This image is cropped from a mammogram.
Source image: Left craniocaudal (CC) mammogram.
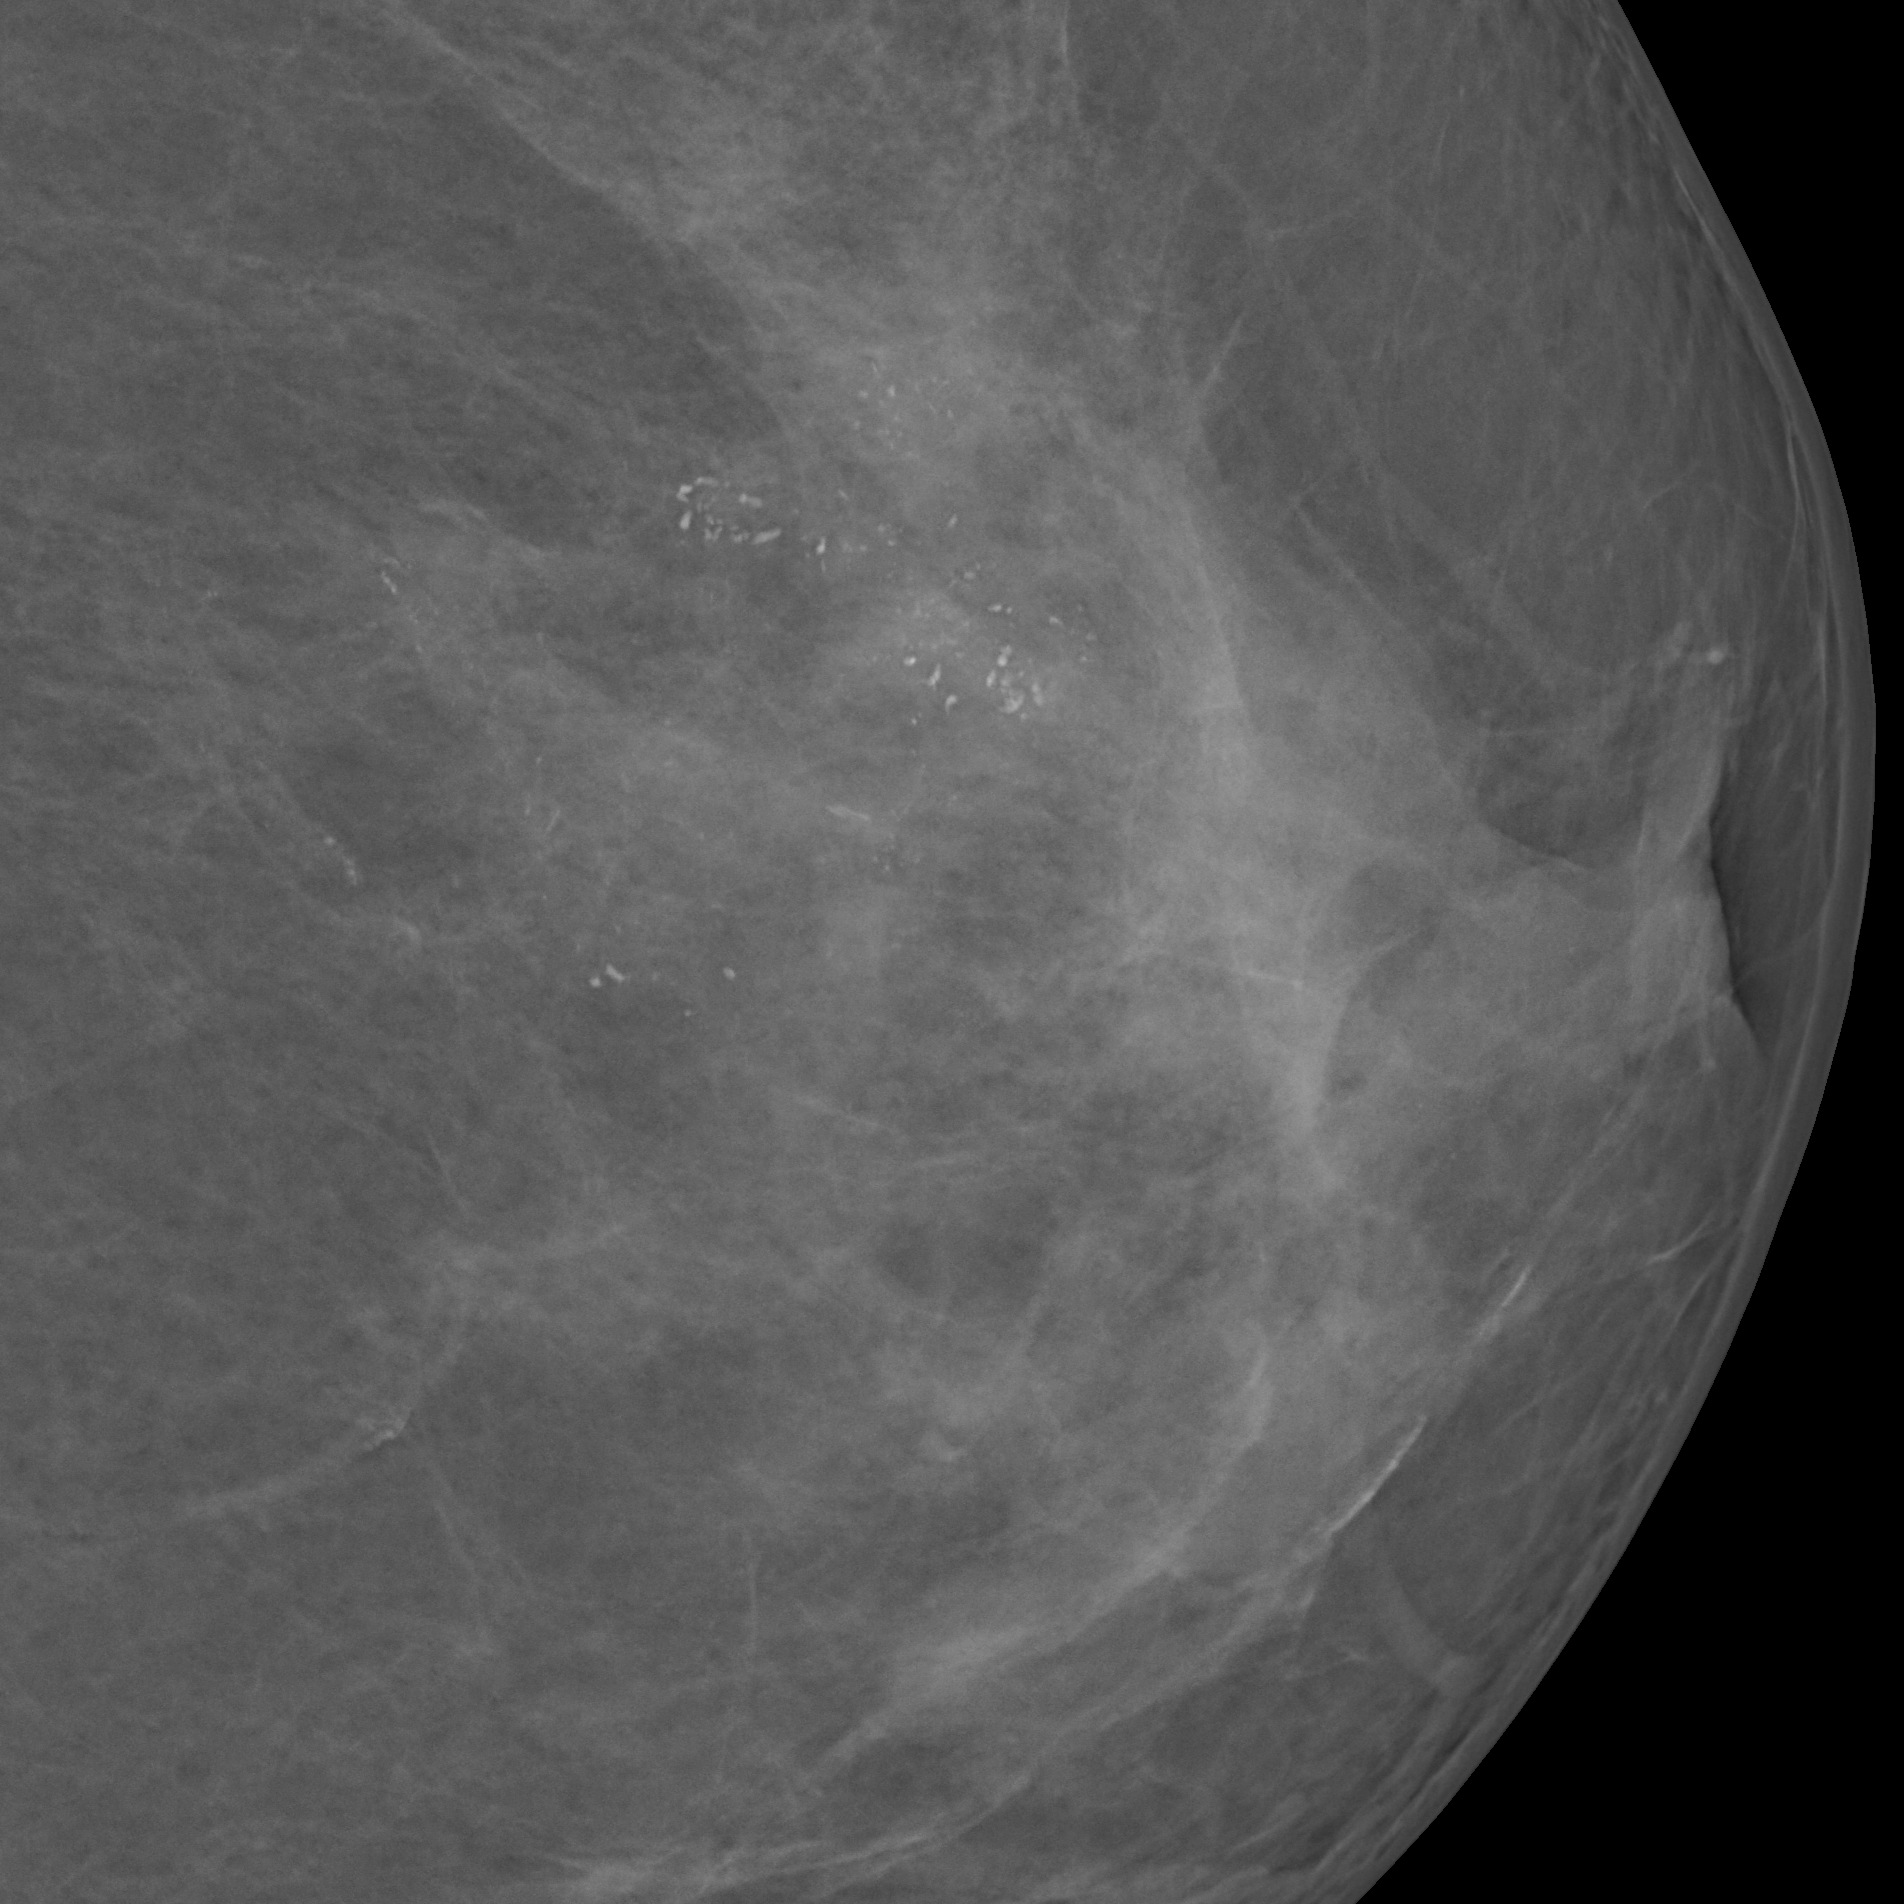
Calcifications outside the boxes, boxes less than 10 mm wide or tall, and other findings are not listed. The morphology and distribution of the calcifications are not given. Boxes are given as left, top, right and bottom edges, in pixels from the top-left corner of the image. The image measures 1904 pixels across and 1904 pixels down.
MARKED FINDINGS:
The radiologists marked calcifications: (left=292, top=353, right=1168, bottom=1011).